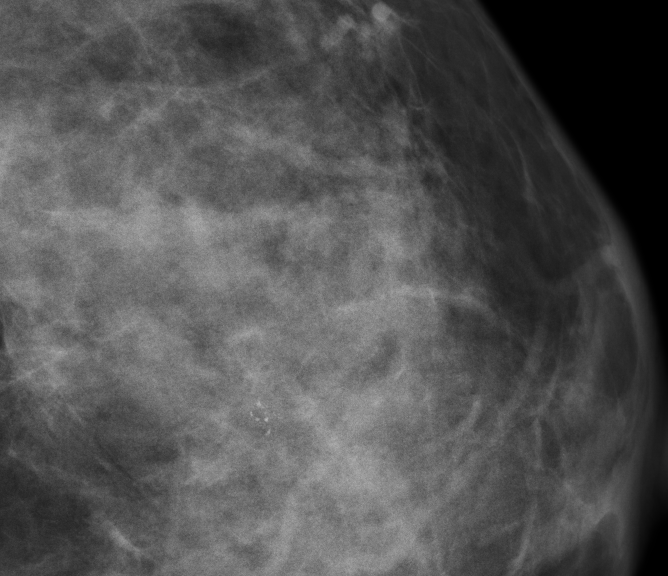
Part of a mammogram, cropped from the full view.
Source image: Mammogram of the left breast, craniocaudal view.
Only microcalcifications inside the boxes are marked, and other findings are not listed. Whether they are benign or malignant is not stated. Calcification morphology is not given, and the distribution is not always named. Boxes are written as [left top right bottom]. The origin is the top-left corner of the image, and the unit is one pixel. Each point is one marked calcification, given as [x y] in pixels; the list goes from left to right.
Marked microcalcifications: [229 382 300 452]
Number of individually marked calcifications: 5
Positions: [251 414]; [257 419]; [258 403]; [266 419]; [268 432]